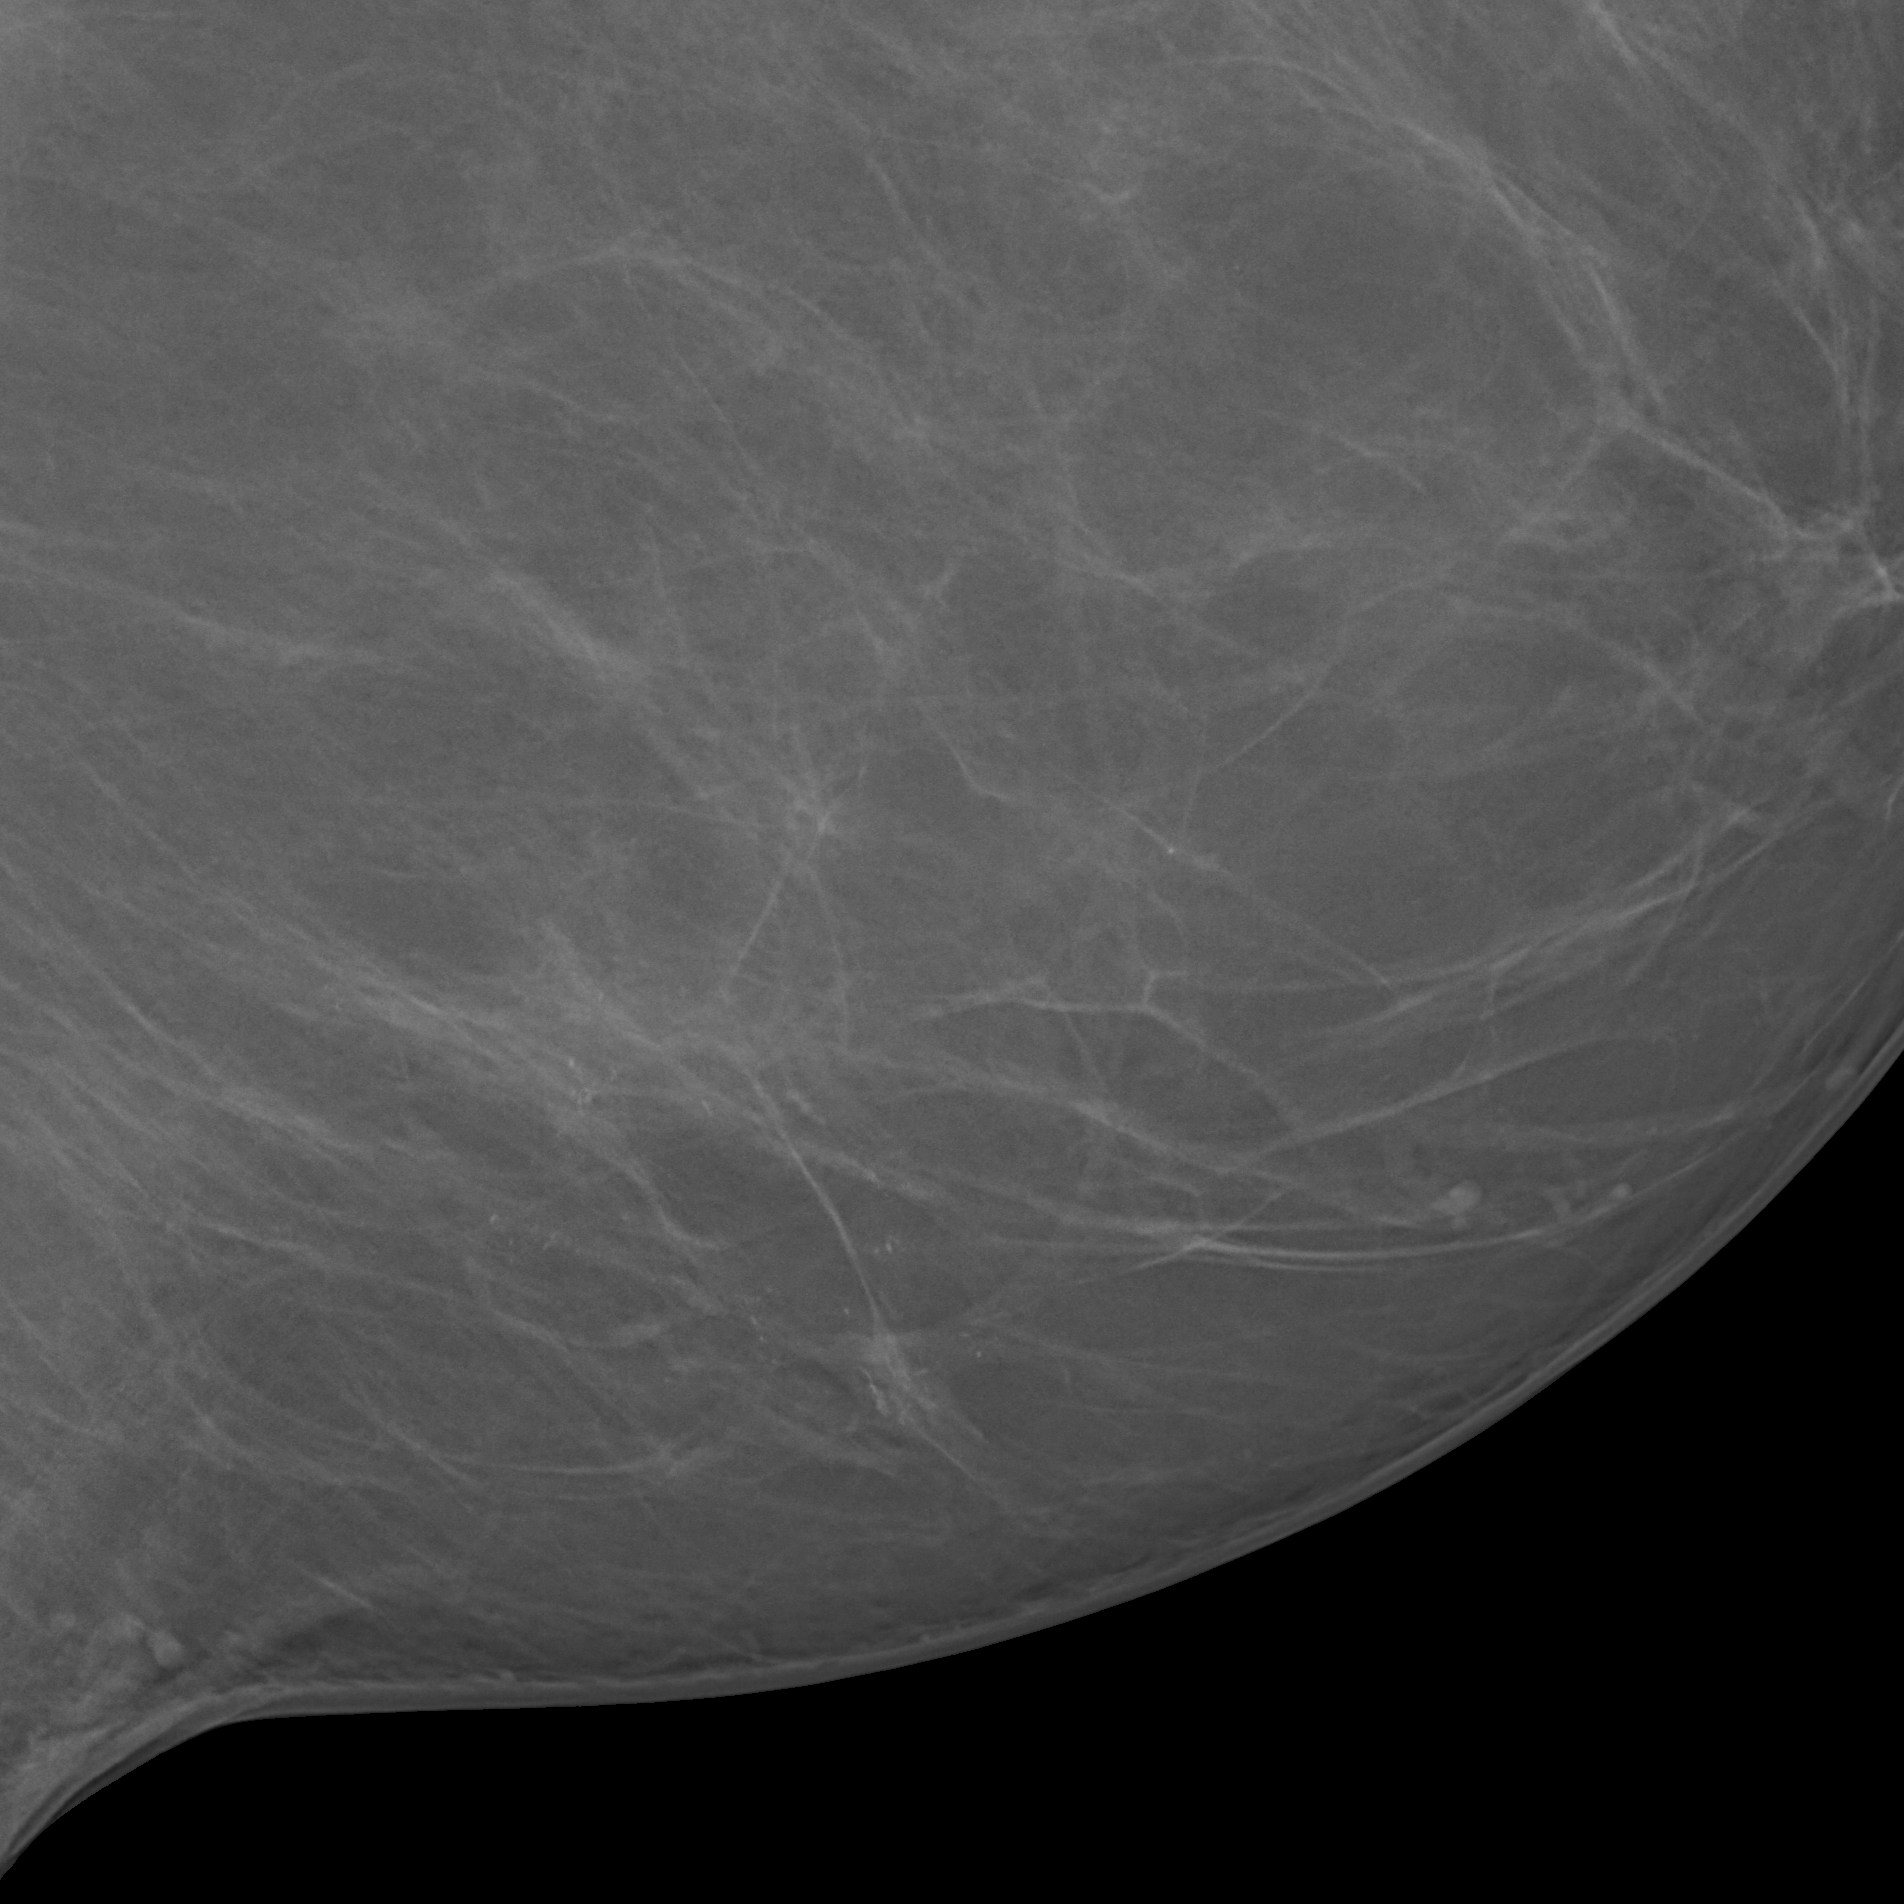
Close-up crop from a mammogram.
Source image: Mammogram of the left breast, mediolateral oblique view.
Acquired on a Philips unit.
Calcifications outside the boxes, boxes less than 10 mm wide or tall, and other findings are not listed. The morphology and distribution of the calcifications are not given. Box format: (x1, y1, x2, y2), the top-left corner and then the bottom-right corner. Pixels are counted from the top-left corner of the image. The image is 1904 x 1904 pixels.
Marked: calcifications, at (417, 981, 1094, 1452).